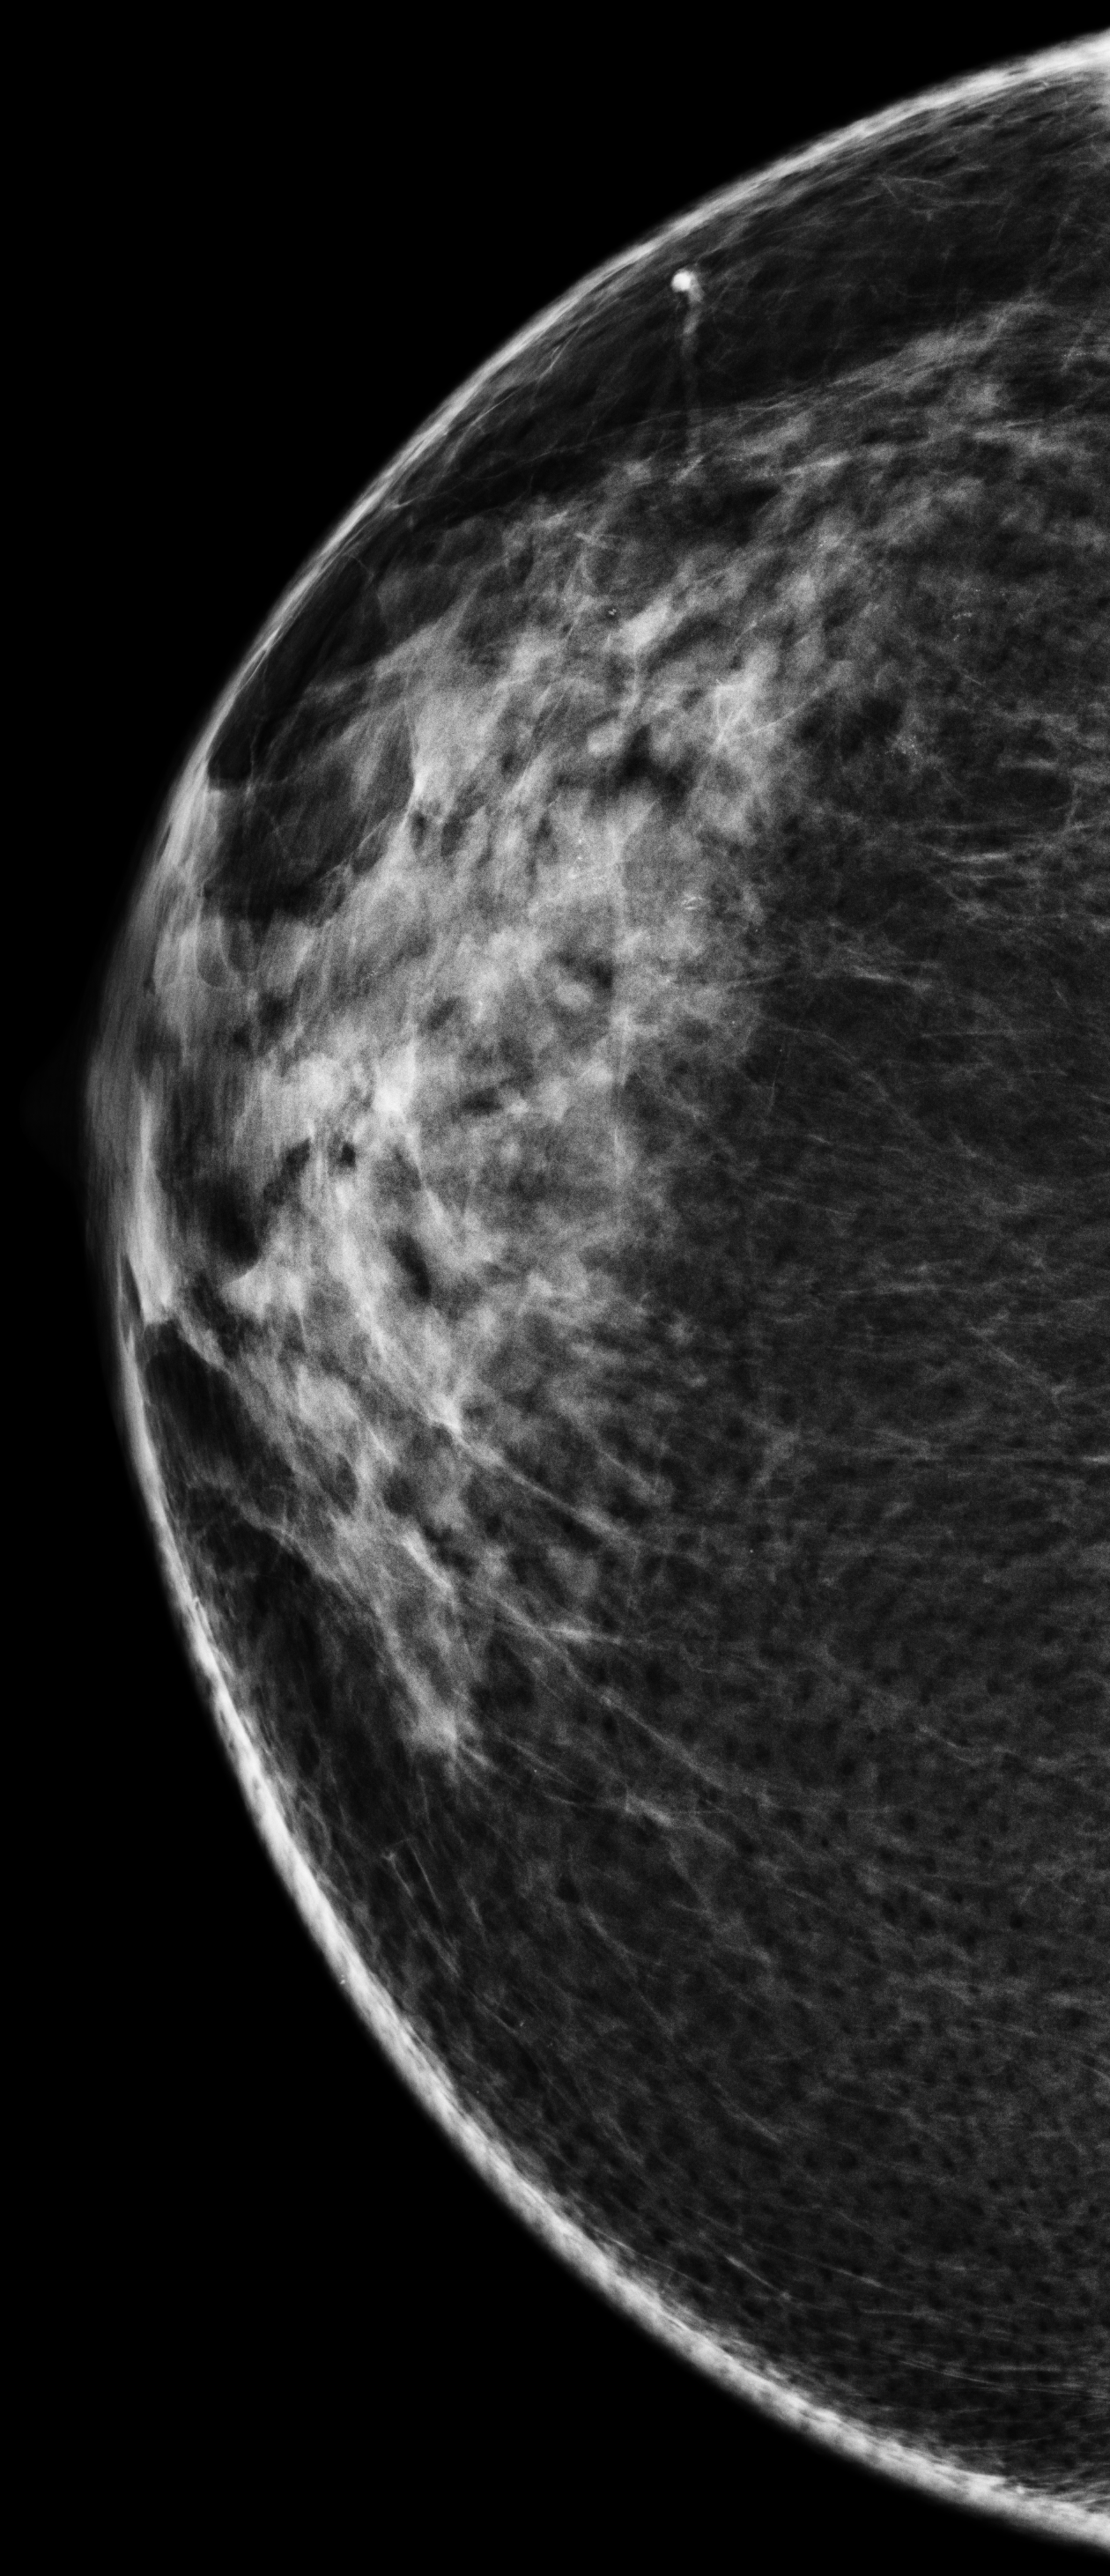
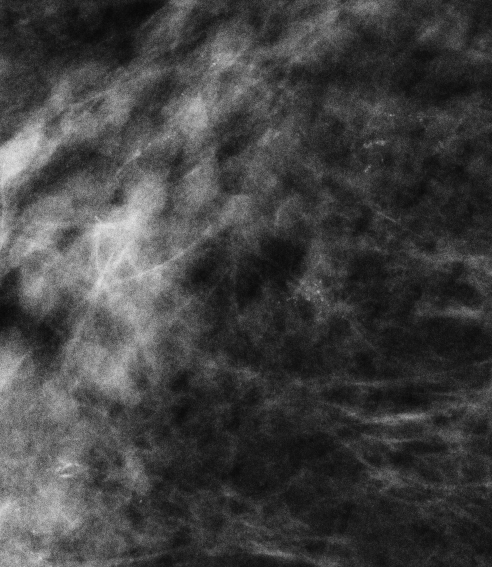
Digital mammography, right breast, CC projection.
Acquired on a Hologic unit.
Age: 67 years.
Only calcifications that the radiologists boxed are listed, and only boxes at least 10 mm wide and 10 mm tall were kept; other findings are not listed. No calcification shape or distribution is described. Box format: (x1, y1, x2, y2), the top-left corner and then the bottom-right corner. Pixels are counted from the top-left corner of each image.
Marked calcifications in image 1: (869, 570, 995, 786)
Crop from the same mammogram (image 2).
Marked calcifications in image 2: (268, 92, 412, 337)